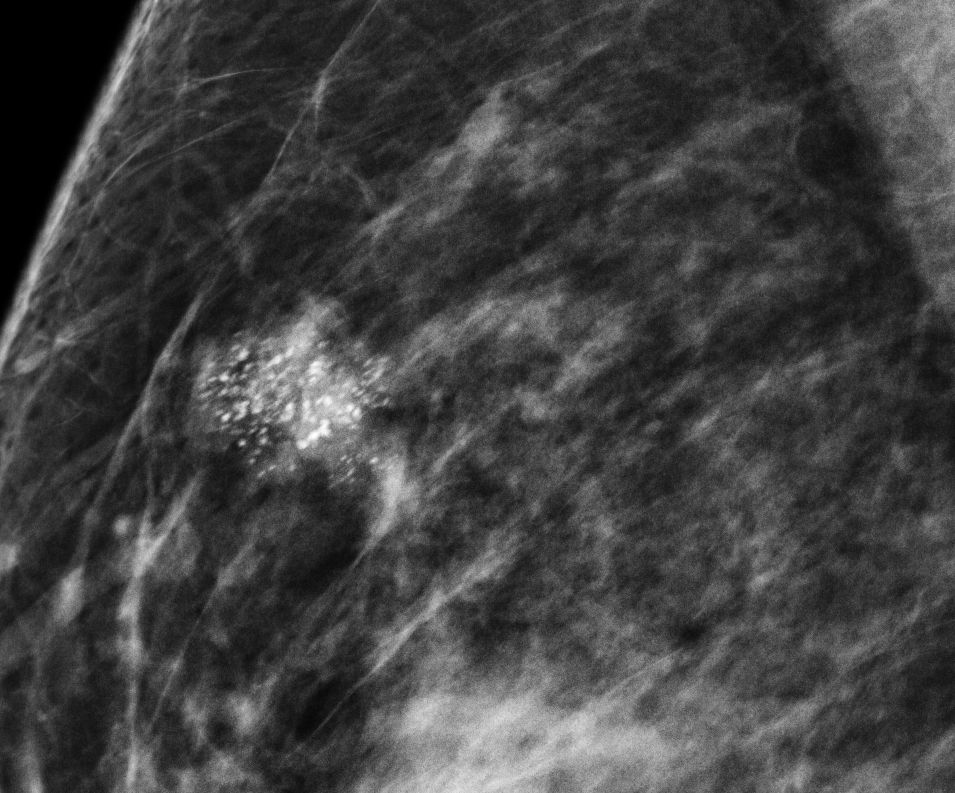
This image is cropped from a mammogram.
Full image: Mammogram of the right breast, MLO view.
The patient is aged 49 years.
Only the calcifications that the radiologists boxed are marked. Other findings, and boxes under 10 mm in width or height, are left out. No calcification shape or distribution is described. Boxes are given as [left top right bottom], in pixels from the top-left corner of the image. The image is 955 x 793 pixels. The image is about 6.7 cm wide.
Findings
The radiologists marked microcalcifications: [167 284 436 523].
Size of the box: about 19 x 17 mm (width x height).